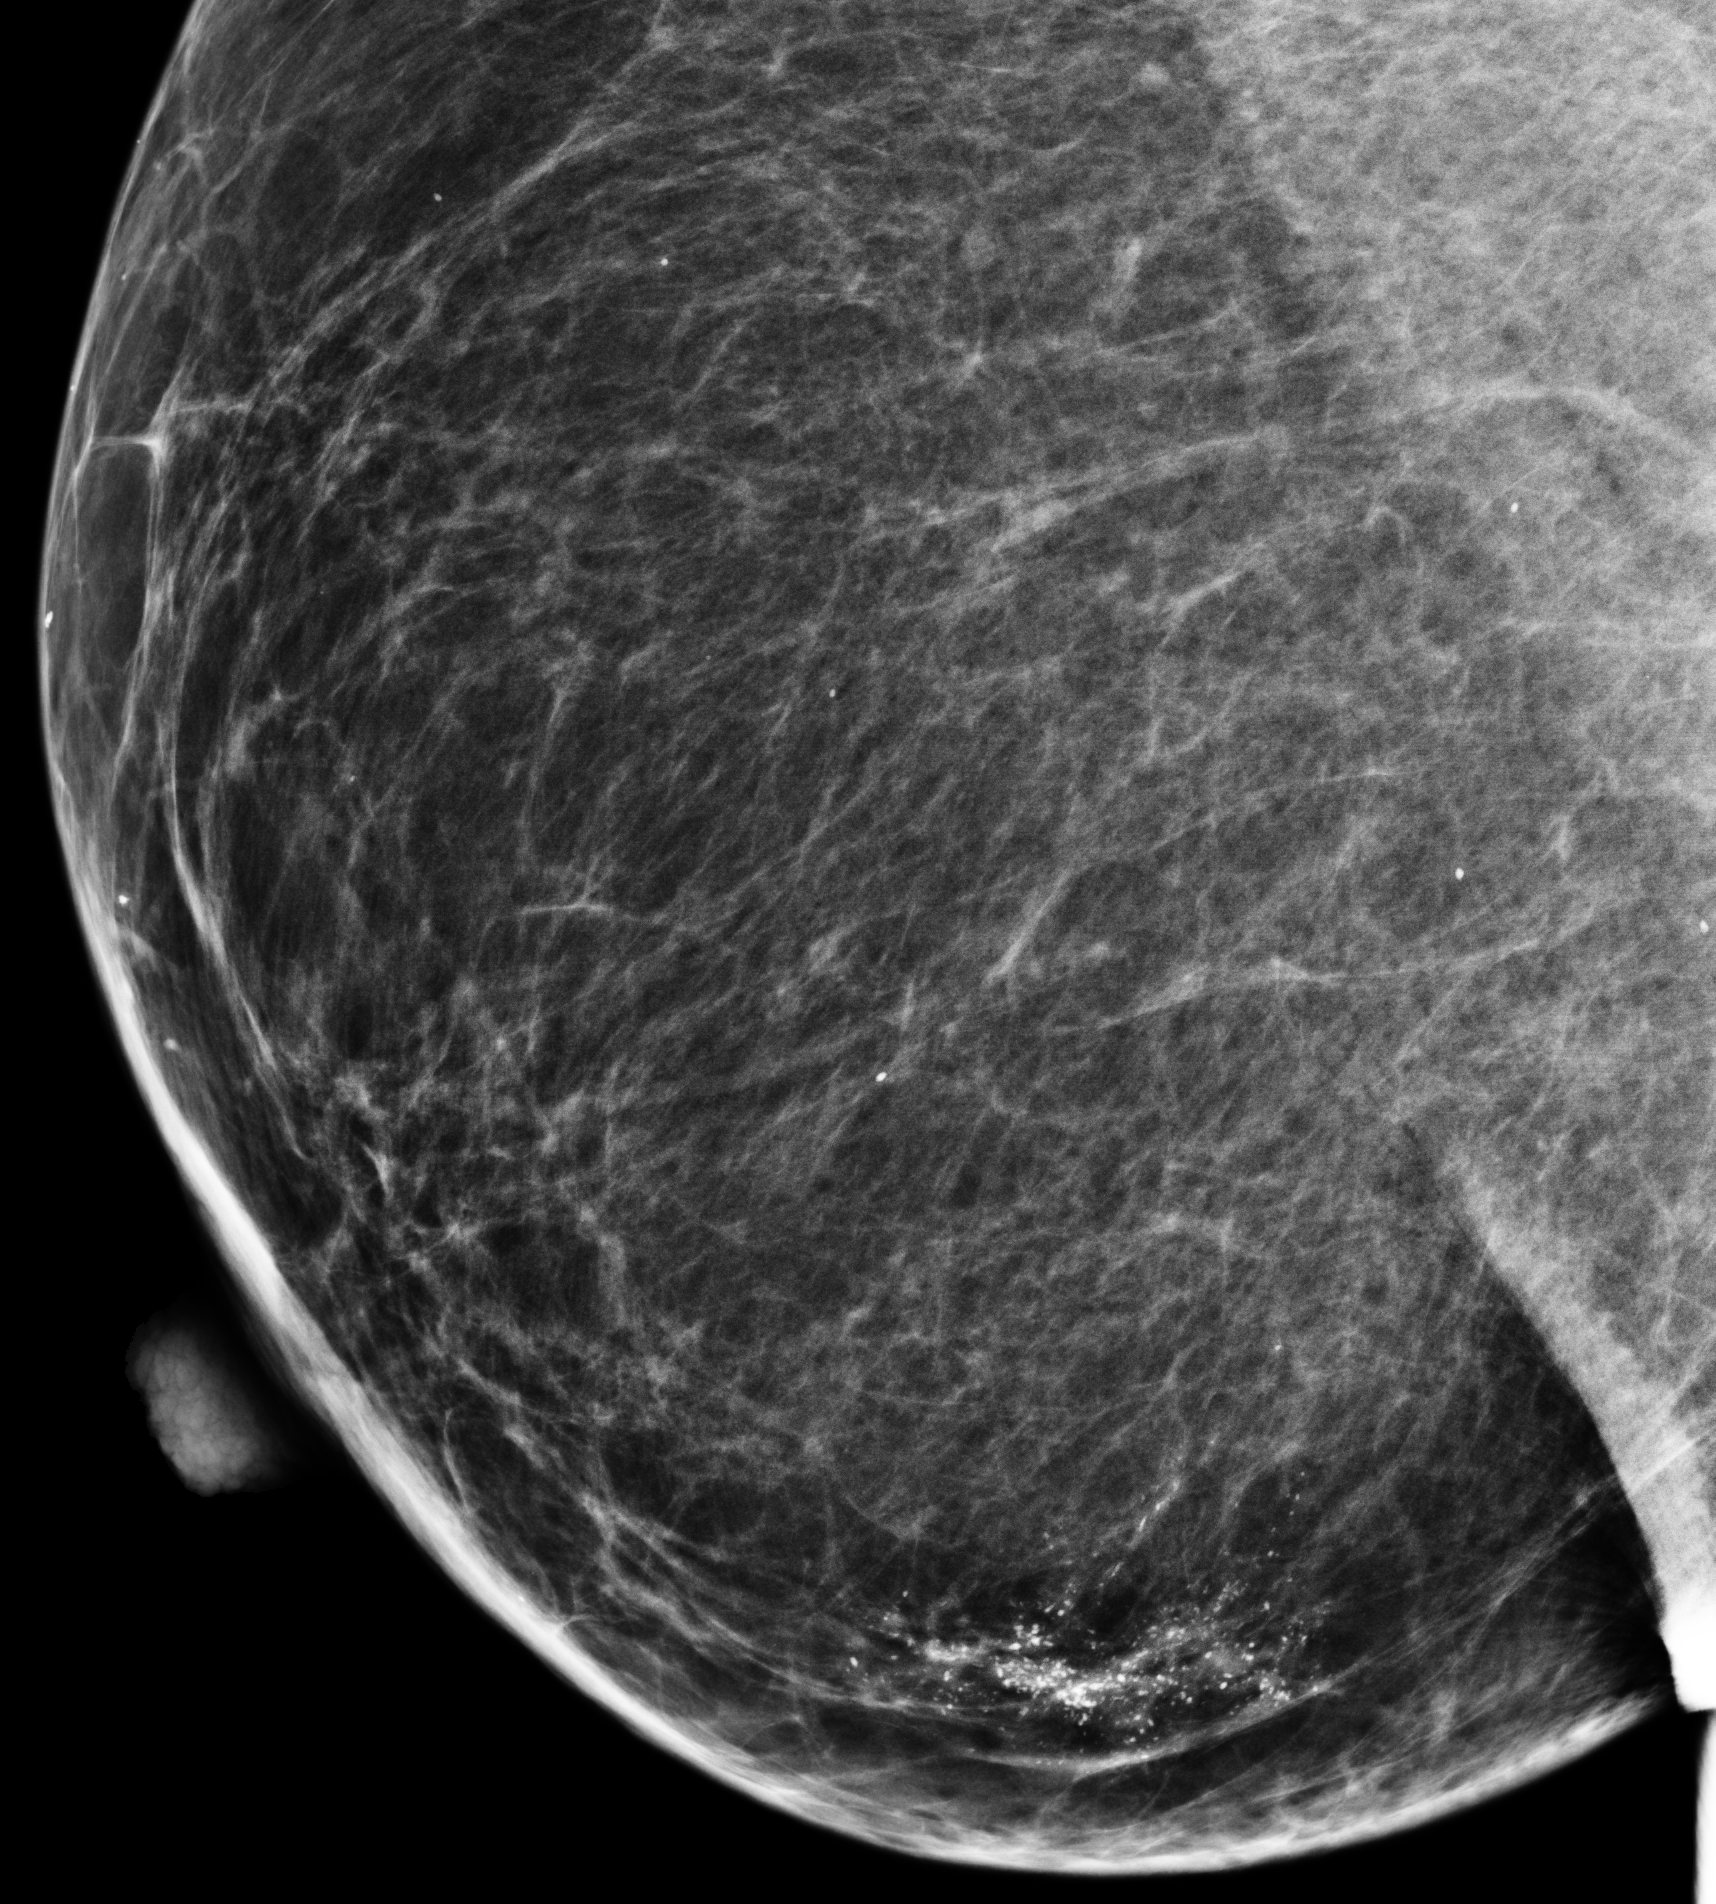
This image is cropped from a mammogram.
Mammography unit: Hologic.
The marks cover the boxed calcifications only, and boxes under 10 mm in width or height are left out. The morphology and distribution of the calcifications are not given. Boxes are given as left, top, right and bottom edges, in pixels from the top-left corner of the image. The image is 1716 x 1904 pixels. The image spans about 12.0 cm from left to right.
In the image, one box marks microcalcifications, at (left=786, top=1440, right=1404, bottom=1781).
Size of the box: about 43 x 24 mm (width x height).